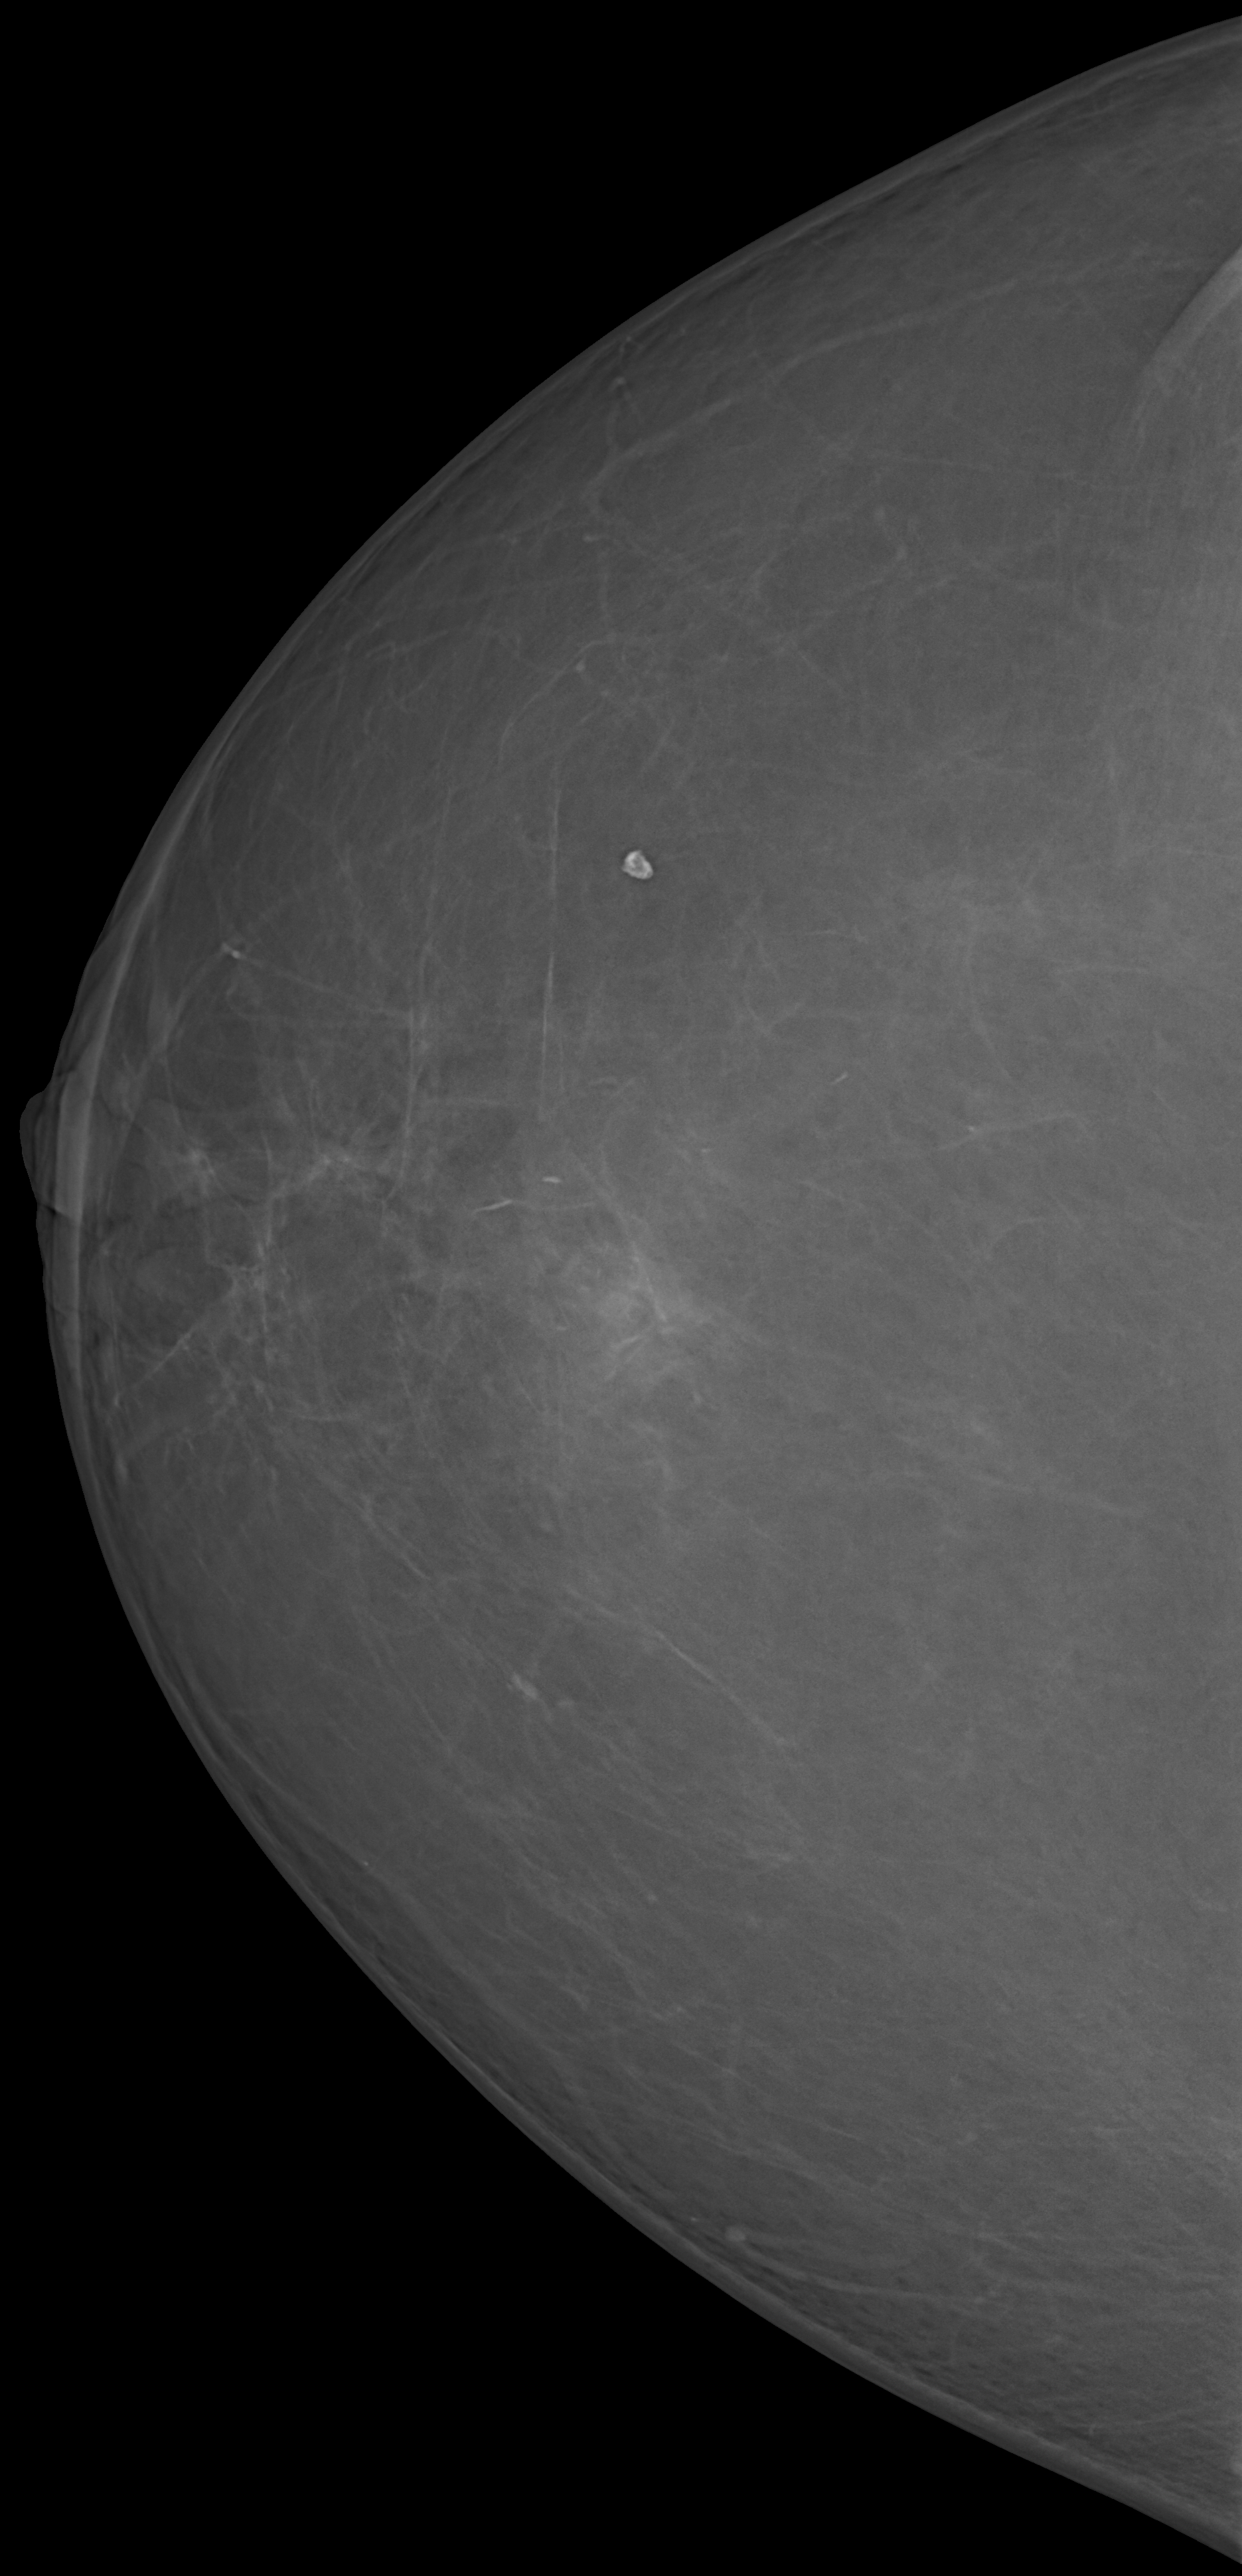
This is the CC view of the right breast.
Mammography unit: Philips.
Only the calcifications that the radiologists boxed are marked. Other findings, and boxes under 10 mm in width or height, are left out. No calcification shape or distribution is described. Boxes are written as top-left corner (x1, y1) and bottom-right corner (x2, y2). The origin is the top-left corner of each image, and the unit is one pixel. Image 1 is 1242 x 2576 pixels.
Marked microcalcifications in image 1: {"x1": 534, "y1": 1234, "x2": 707, "y2": 1394}
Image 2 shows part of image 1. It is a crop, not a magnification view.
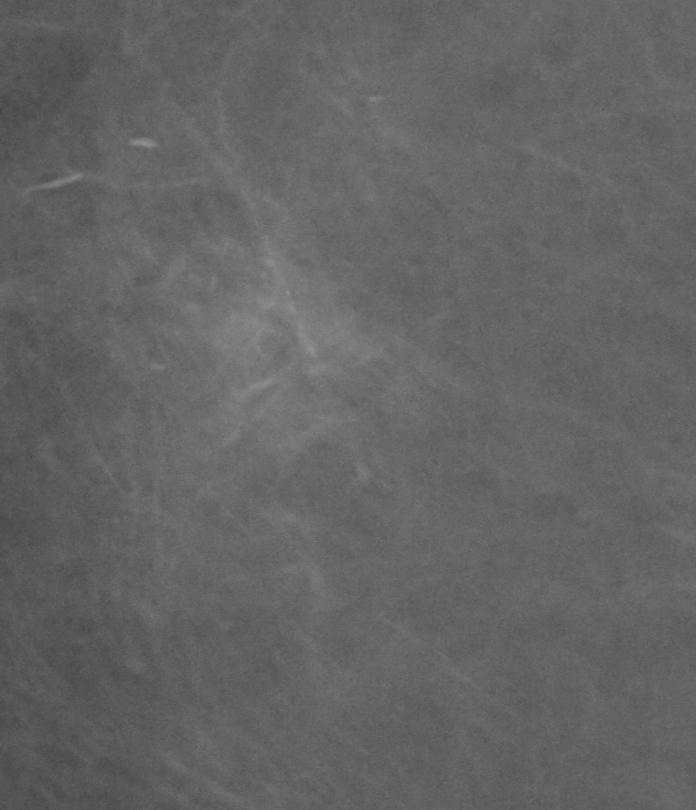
Marked microcalcifications in image 2: {"x1": 117, "y1": 225, "x2": 377, "y2": 466}